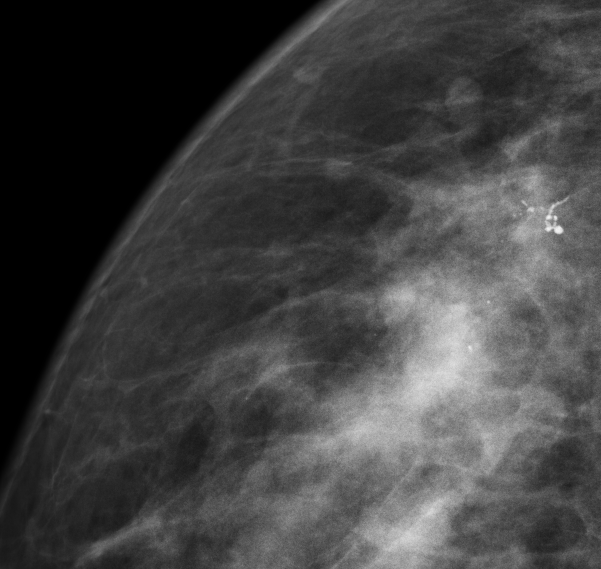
Close-up crop from a mammogram.
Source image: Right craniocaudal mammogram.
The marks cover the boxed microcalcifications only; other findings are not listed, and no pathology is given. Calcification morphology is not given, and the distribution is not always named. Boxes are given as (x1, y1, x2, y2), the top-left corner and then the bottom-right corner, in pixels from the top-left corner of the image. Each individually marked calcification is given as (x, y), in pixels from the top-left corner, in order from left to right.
Marked microcalcifications: (443, 178, 588, 363)
Number of individually marked calcifications: 12
Positions: (469, 347); (488, 302); (502, 241); (514, 215); (520, 214); (523, 201); (531, 209); (548, 217); (548, 228); (553, 206); (555, 217); (558, 230)